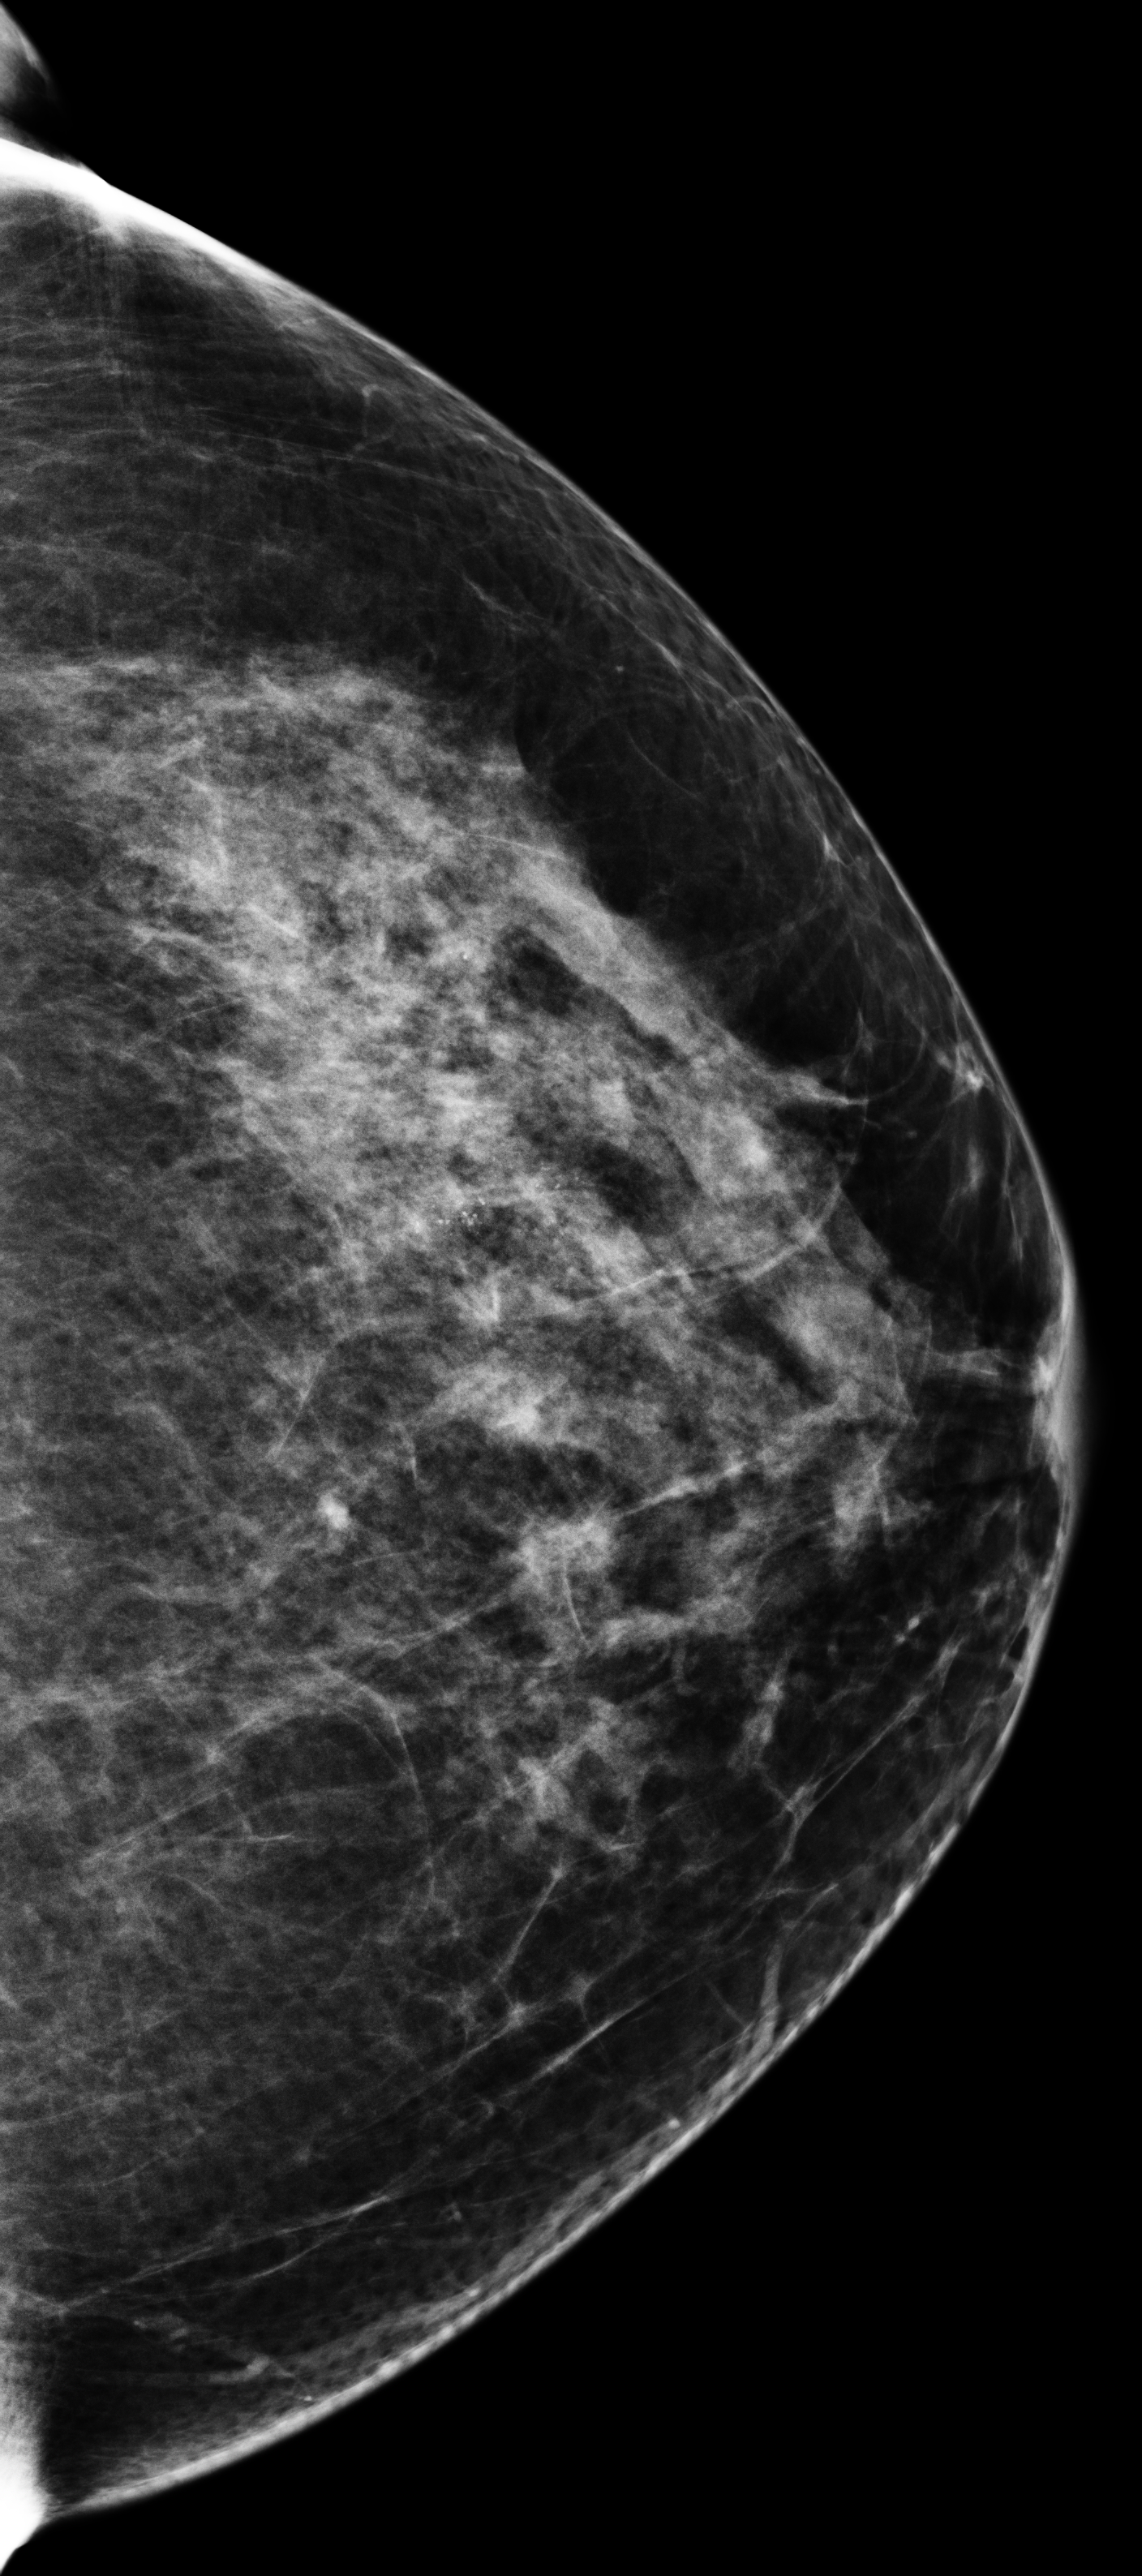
Examination: mammography. Left breast, craniocaudal (CC) view.
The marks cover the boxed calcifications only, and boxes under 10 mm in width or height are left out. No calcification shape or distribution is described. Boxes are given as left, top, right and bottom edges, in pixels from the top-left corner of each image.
Marked calcifications in image 1: {"left": 431, "top": 1122, "right": 591, "bottom": 1240}
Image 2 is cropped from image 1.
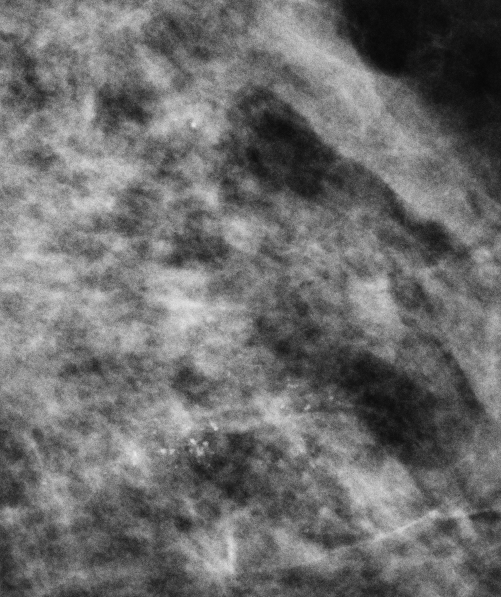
Marked calcifications in image 2: {"left": 152, "top": 328, "right": 349, "bottom": 474}